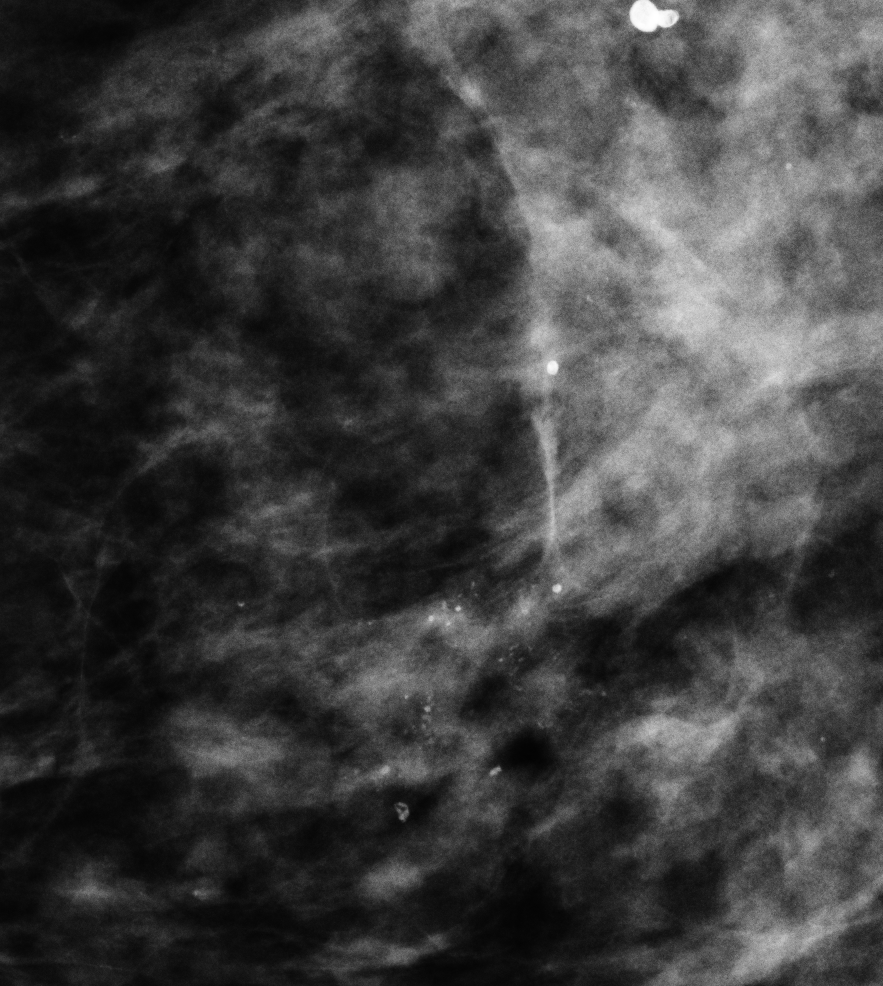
Part of a mammogram, cropped from the full view.
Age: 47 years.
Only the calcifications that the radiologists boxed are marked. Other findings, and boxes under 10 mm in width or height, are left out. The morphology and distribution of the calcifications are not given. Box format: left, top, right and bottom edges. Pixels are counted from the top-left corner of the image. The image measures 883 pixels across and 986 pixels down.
Calcifications are marked (two boxes): (left=229, top=533, right=581, bottom=832) and (left=306, top=554, right=587, bottom=828).